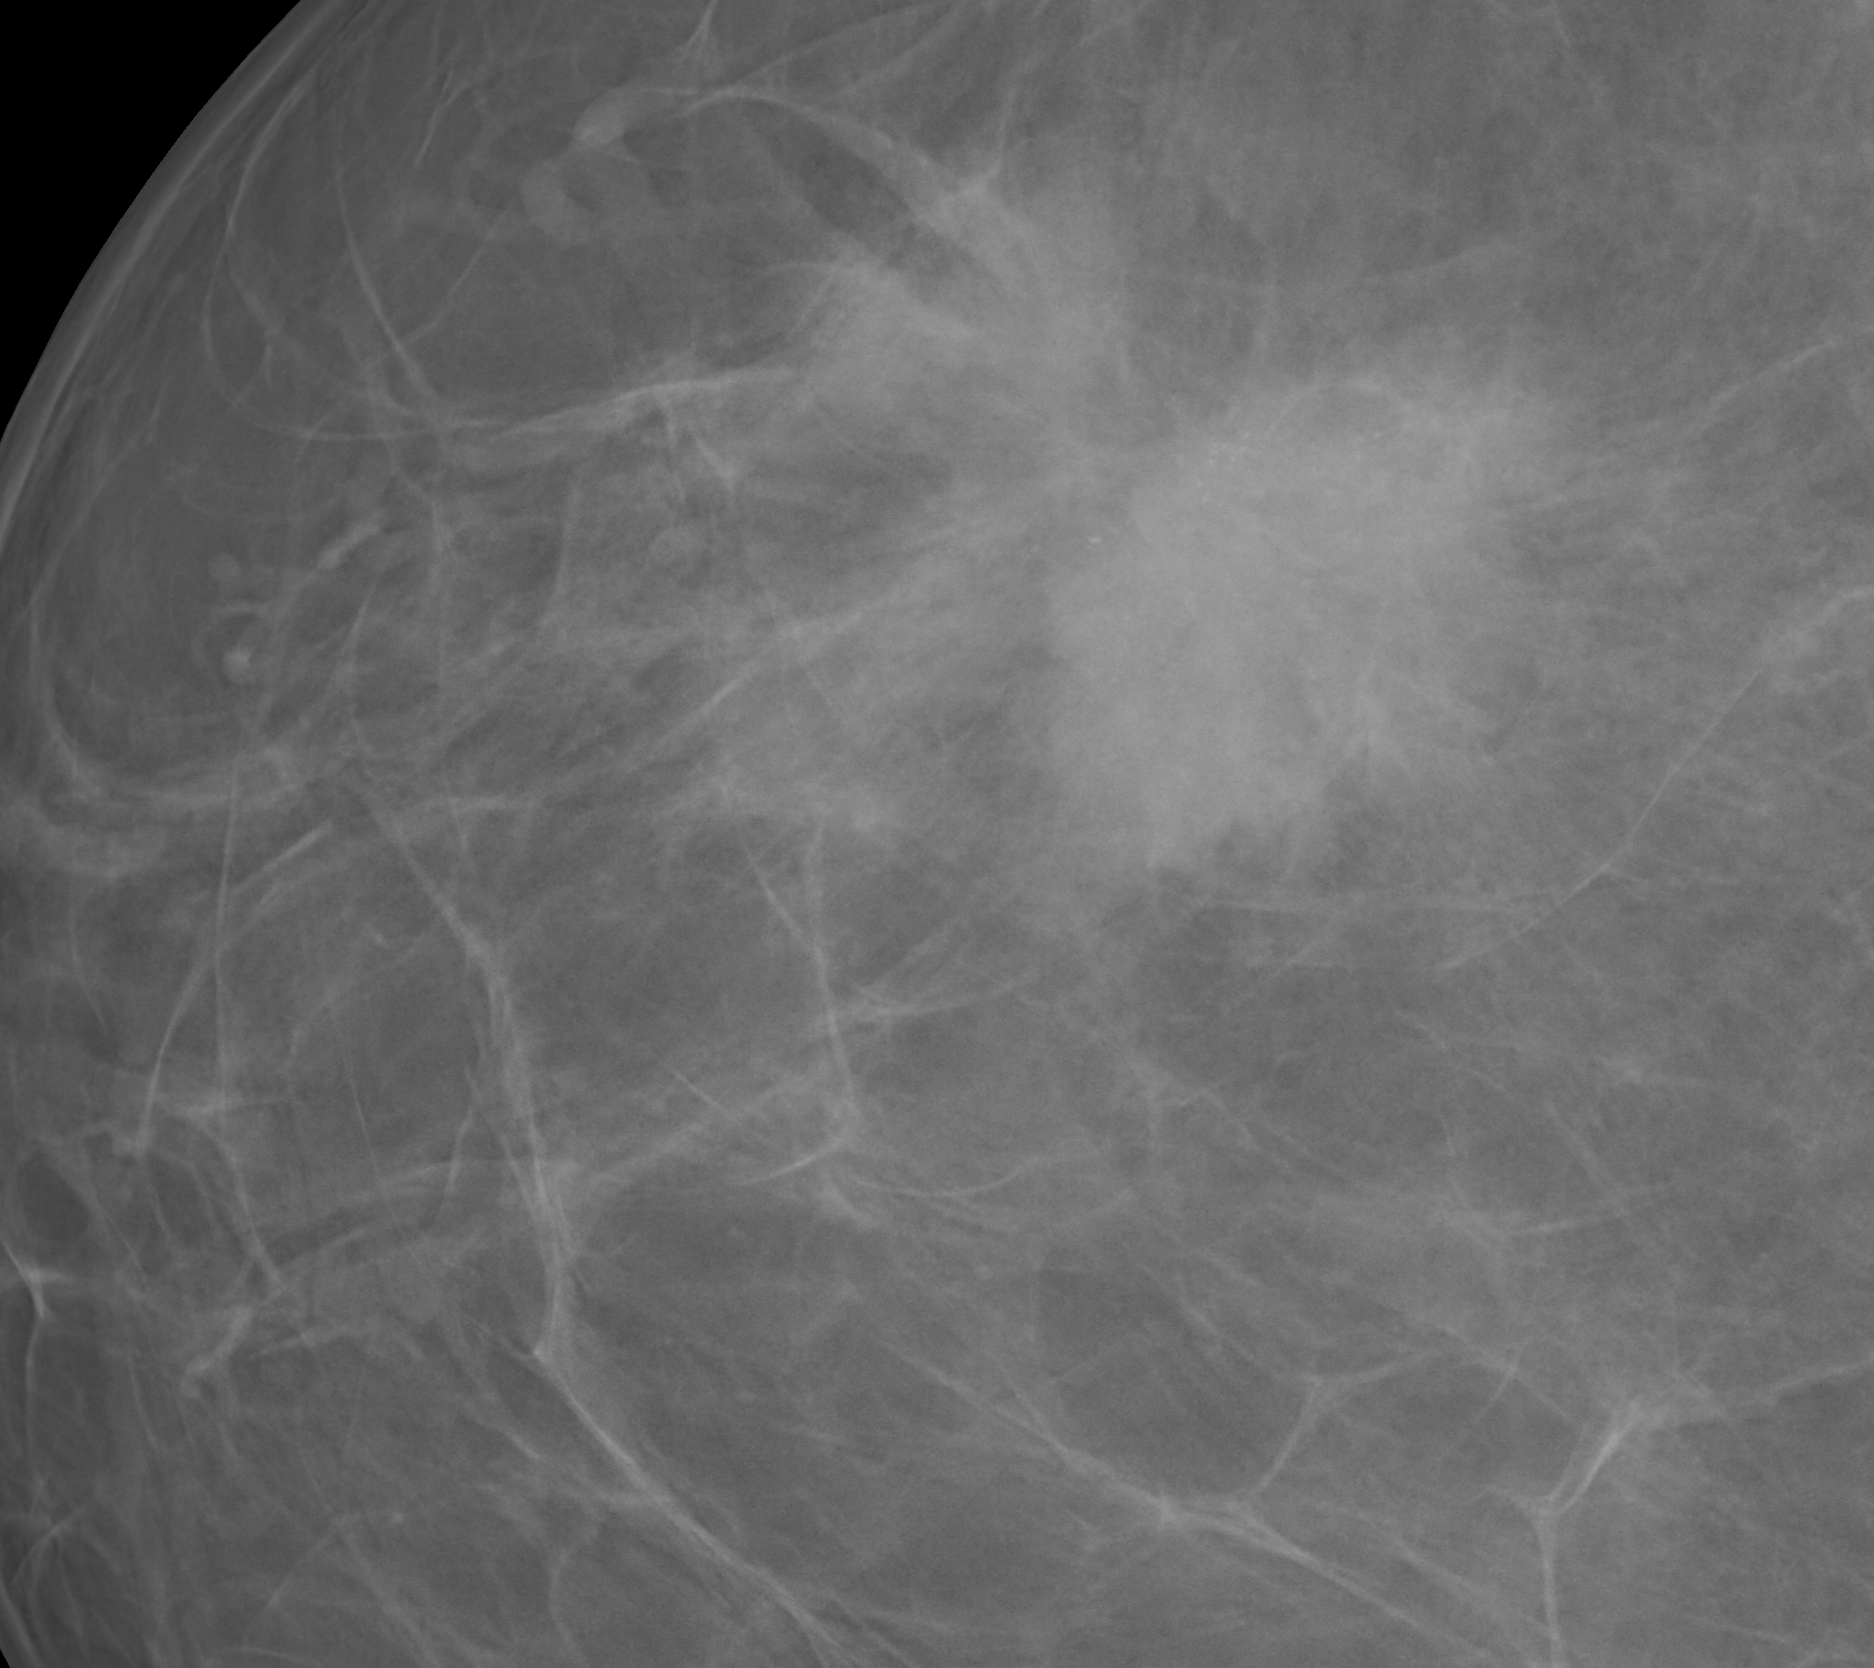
This image is cropped from a mammogram.
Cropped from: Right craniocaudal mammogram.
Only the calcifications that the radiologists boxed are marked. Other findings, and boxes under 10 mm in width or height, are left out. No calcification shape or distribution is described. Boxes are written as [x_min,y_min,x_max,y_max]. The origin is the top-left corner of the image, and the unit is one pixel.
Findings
In the image, one box marks calcifications, at [1003,359,1594,901].